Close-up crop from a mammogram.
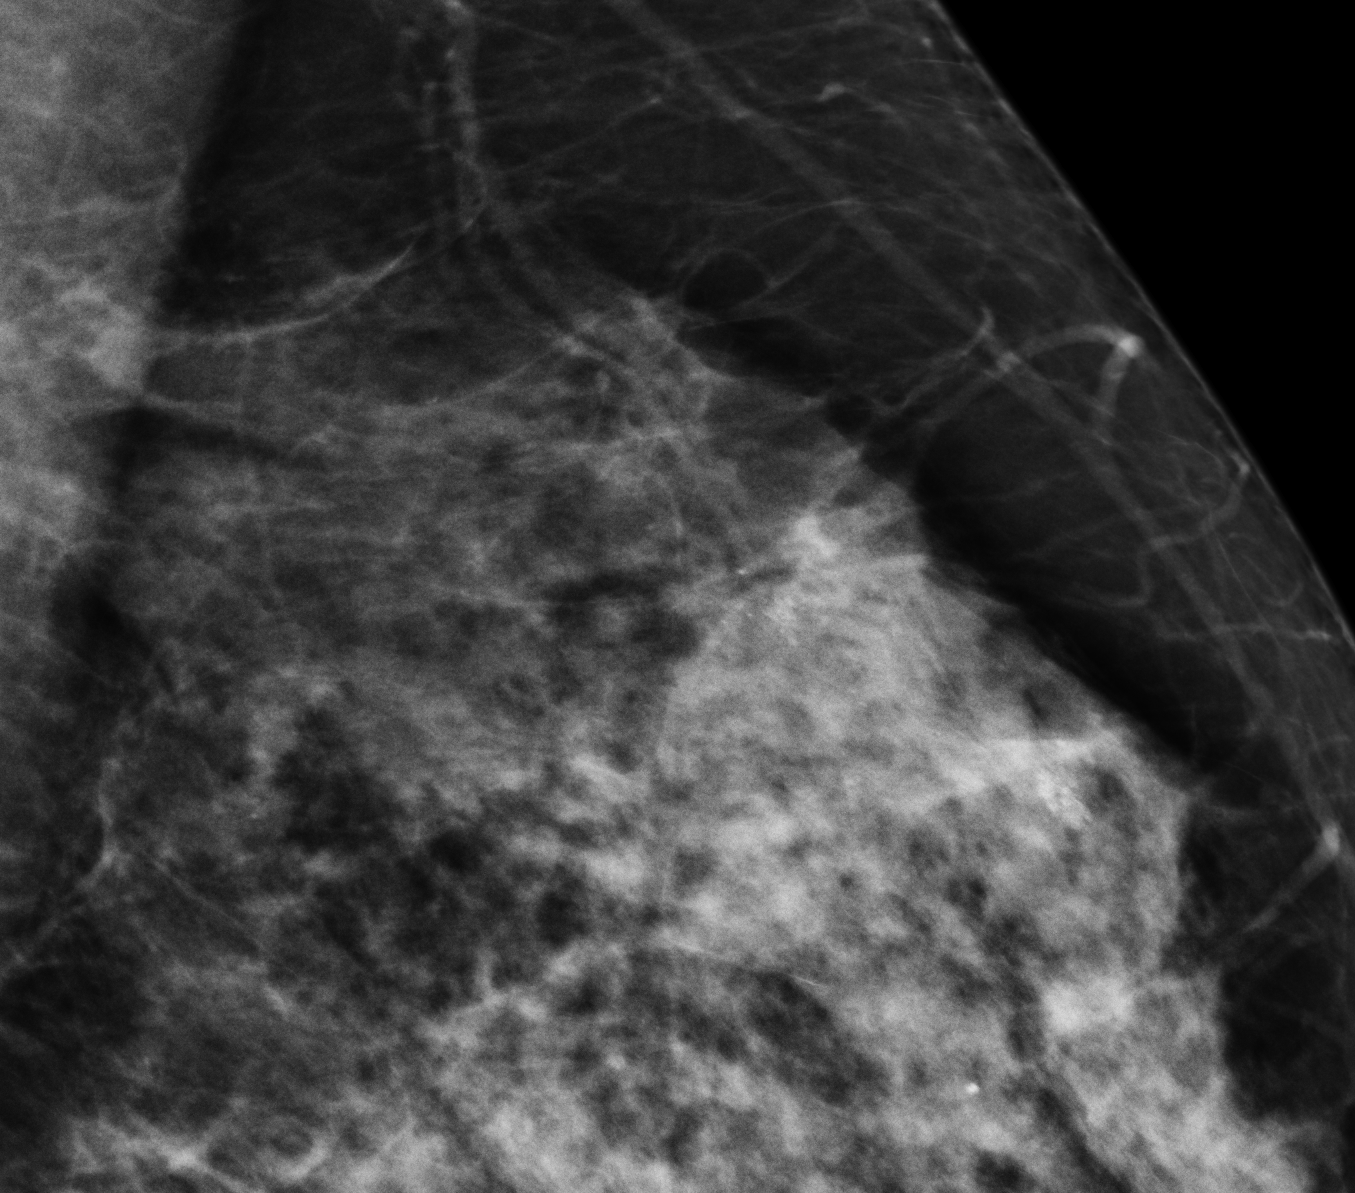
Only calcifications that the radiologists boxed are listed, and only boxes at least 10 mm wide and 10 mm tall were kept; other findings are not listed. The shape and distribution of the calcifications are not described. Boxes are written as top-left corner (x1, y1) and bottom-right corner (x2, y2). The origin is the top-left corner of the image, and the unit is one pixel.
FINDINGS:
In the image, one box marks microcalcifications, at {"x1": 628, "y1": 494, "x2": 1109, "y2": 850}.